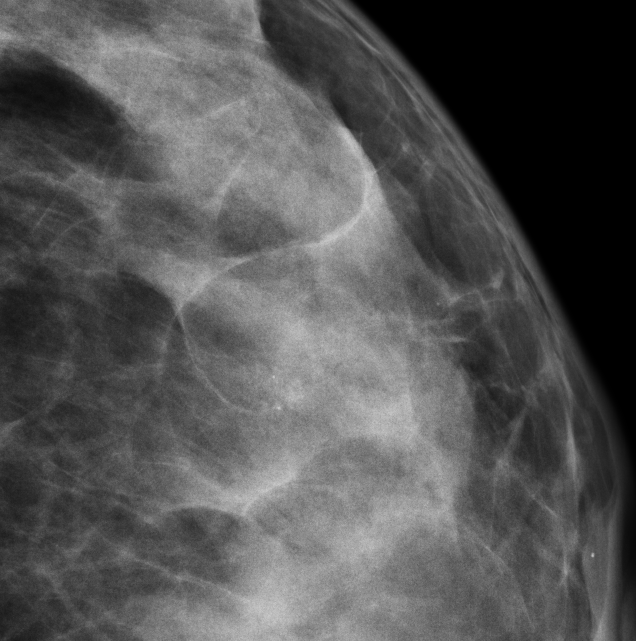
This image is cropped from a mammogram.
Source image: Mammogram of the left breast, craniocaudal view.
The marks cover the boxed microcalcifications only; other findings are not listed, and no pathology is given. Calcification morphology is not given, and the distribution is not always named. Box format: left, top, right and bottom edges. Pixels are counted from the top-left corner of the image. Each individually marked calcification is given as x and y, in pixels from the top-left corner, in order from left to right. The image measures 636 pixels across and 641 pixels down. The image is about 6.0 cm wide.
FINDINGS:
The radiologists marked microcalcifications: {"left": 237, "top": 339, "right": 321, "bottom": 430}.
The box measures about 8 x 9 mm (width x height).
The radiologists marked 2 calcifications individually, at {"x": 273, "y": 377}, {"x": 278, "y": 407}.